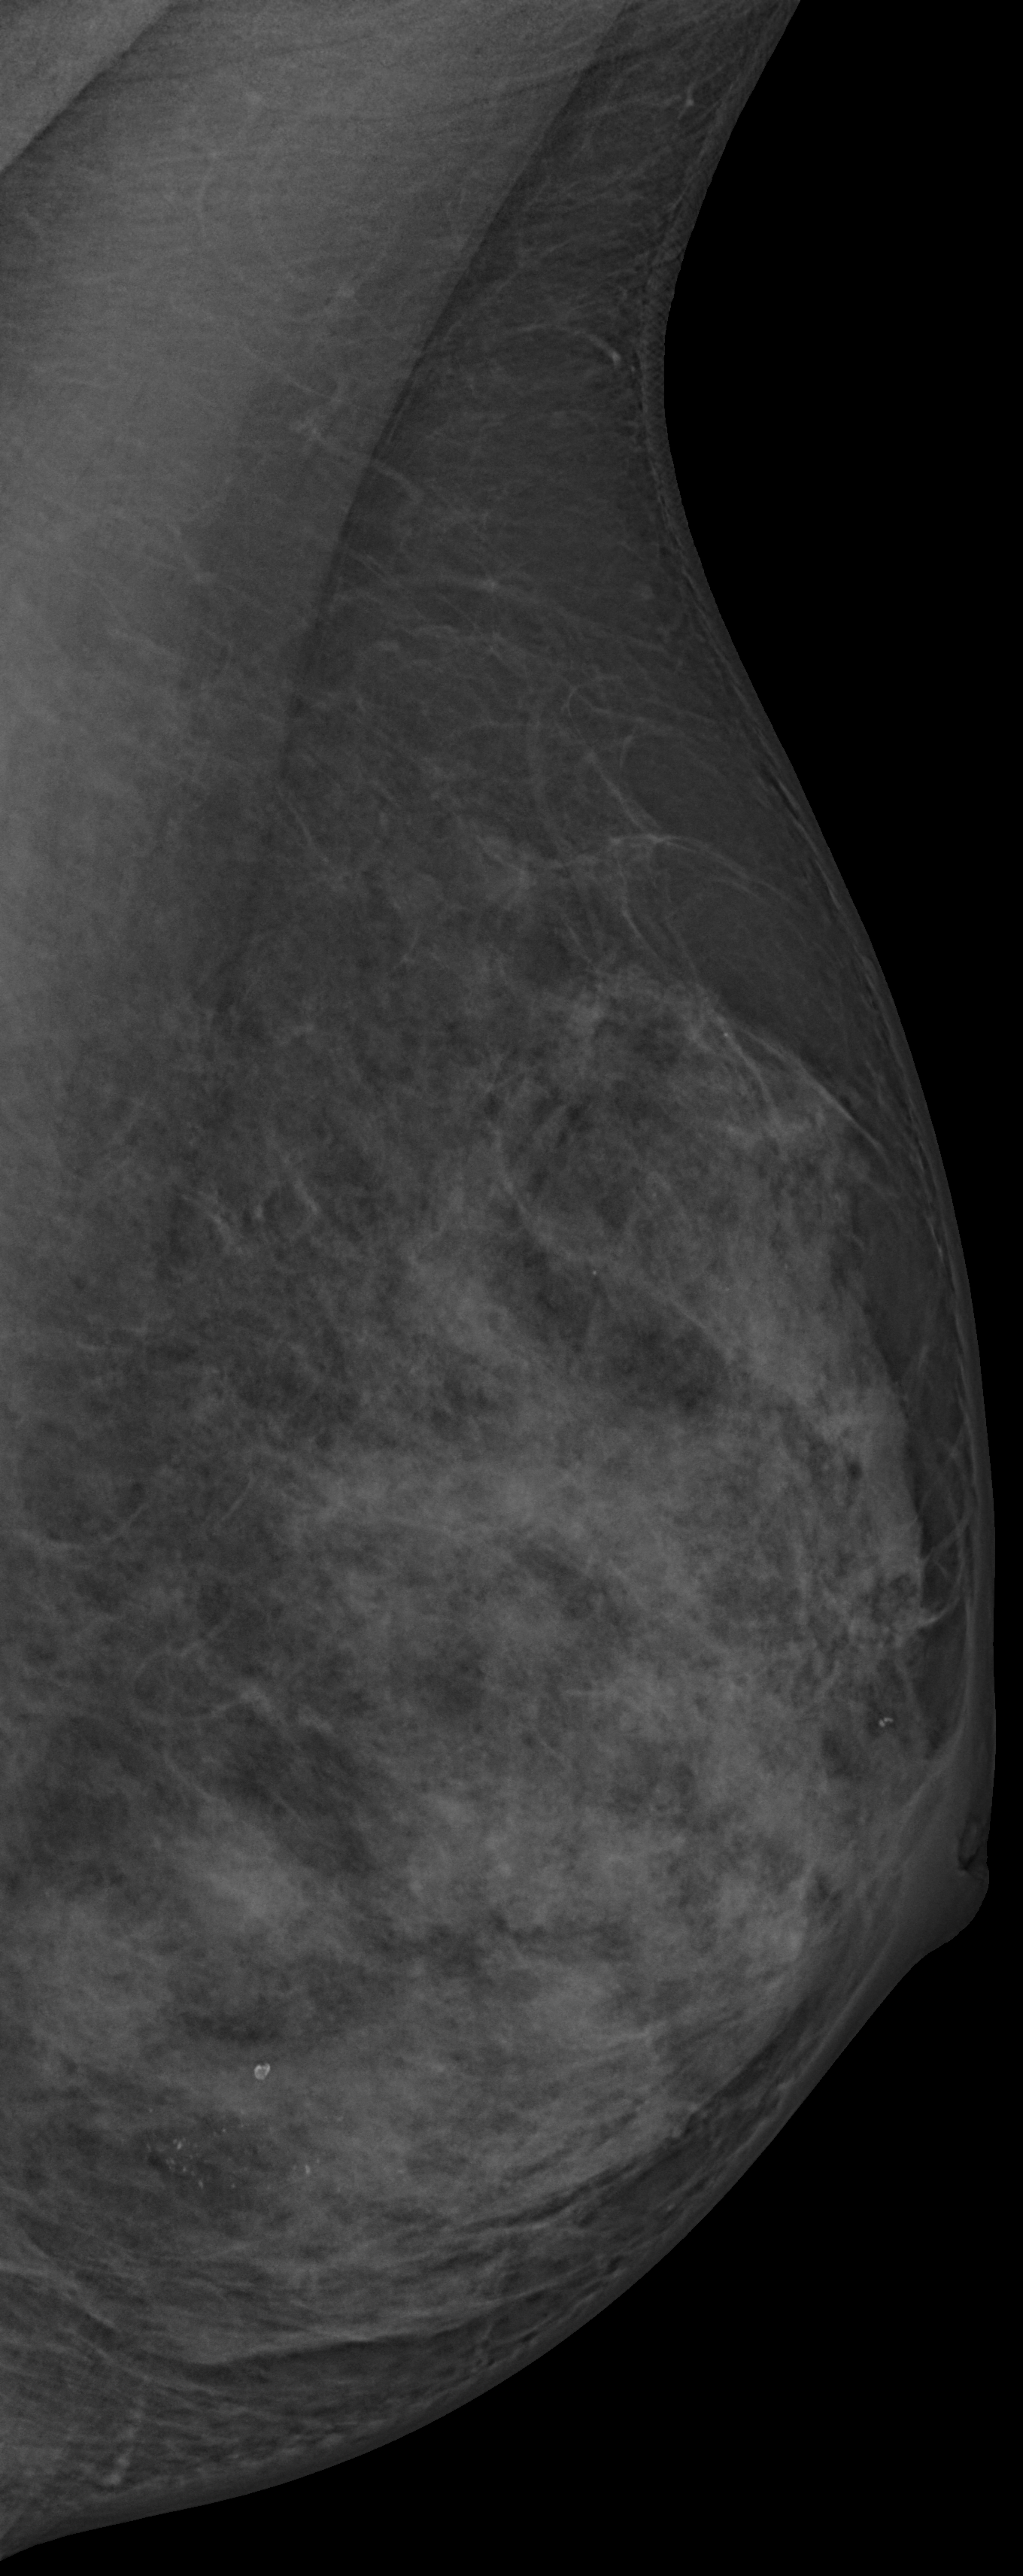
This is the mediolateral oblique (MLO) view of the left breast.
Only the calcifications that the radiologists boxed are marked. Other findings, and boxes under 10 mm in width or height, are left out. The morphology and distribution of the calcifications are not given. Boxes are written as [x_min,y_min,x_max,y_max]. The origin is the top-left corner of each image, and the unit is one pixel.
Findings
Microcalcifications are marked in image 1 (one box): [143,2073,361,2225].
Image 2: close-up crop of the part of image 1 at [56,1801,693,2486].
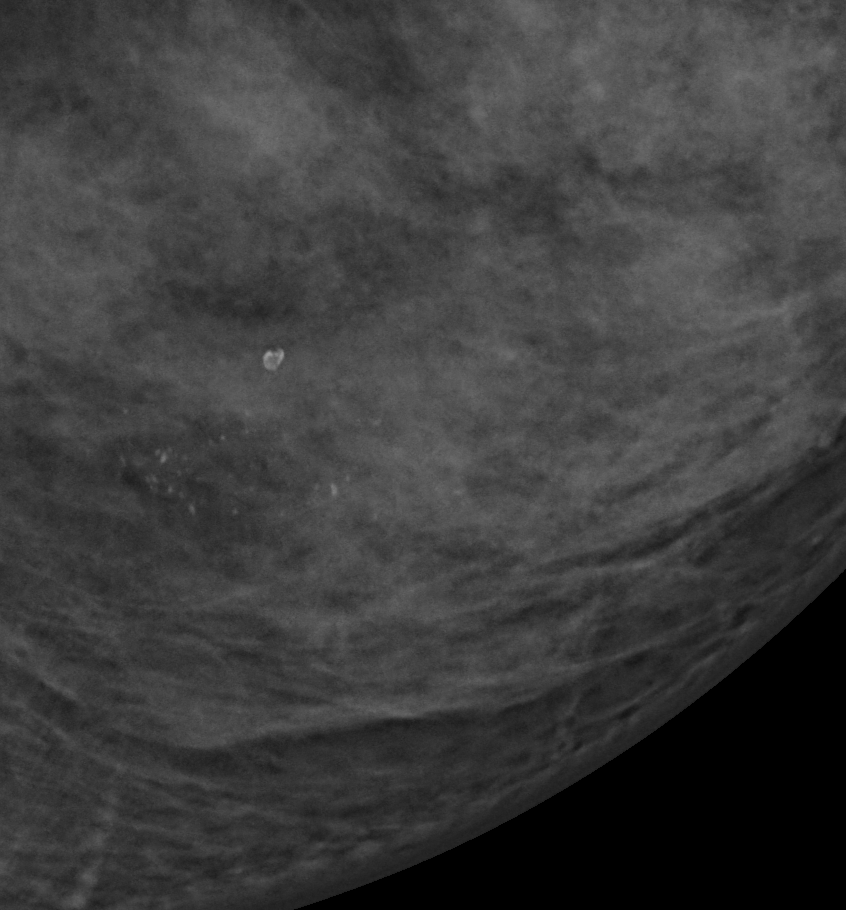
In image 2, the box around the marked calcifications lies at [115,362,405,563].